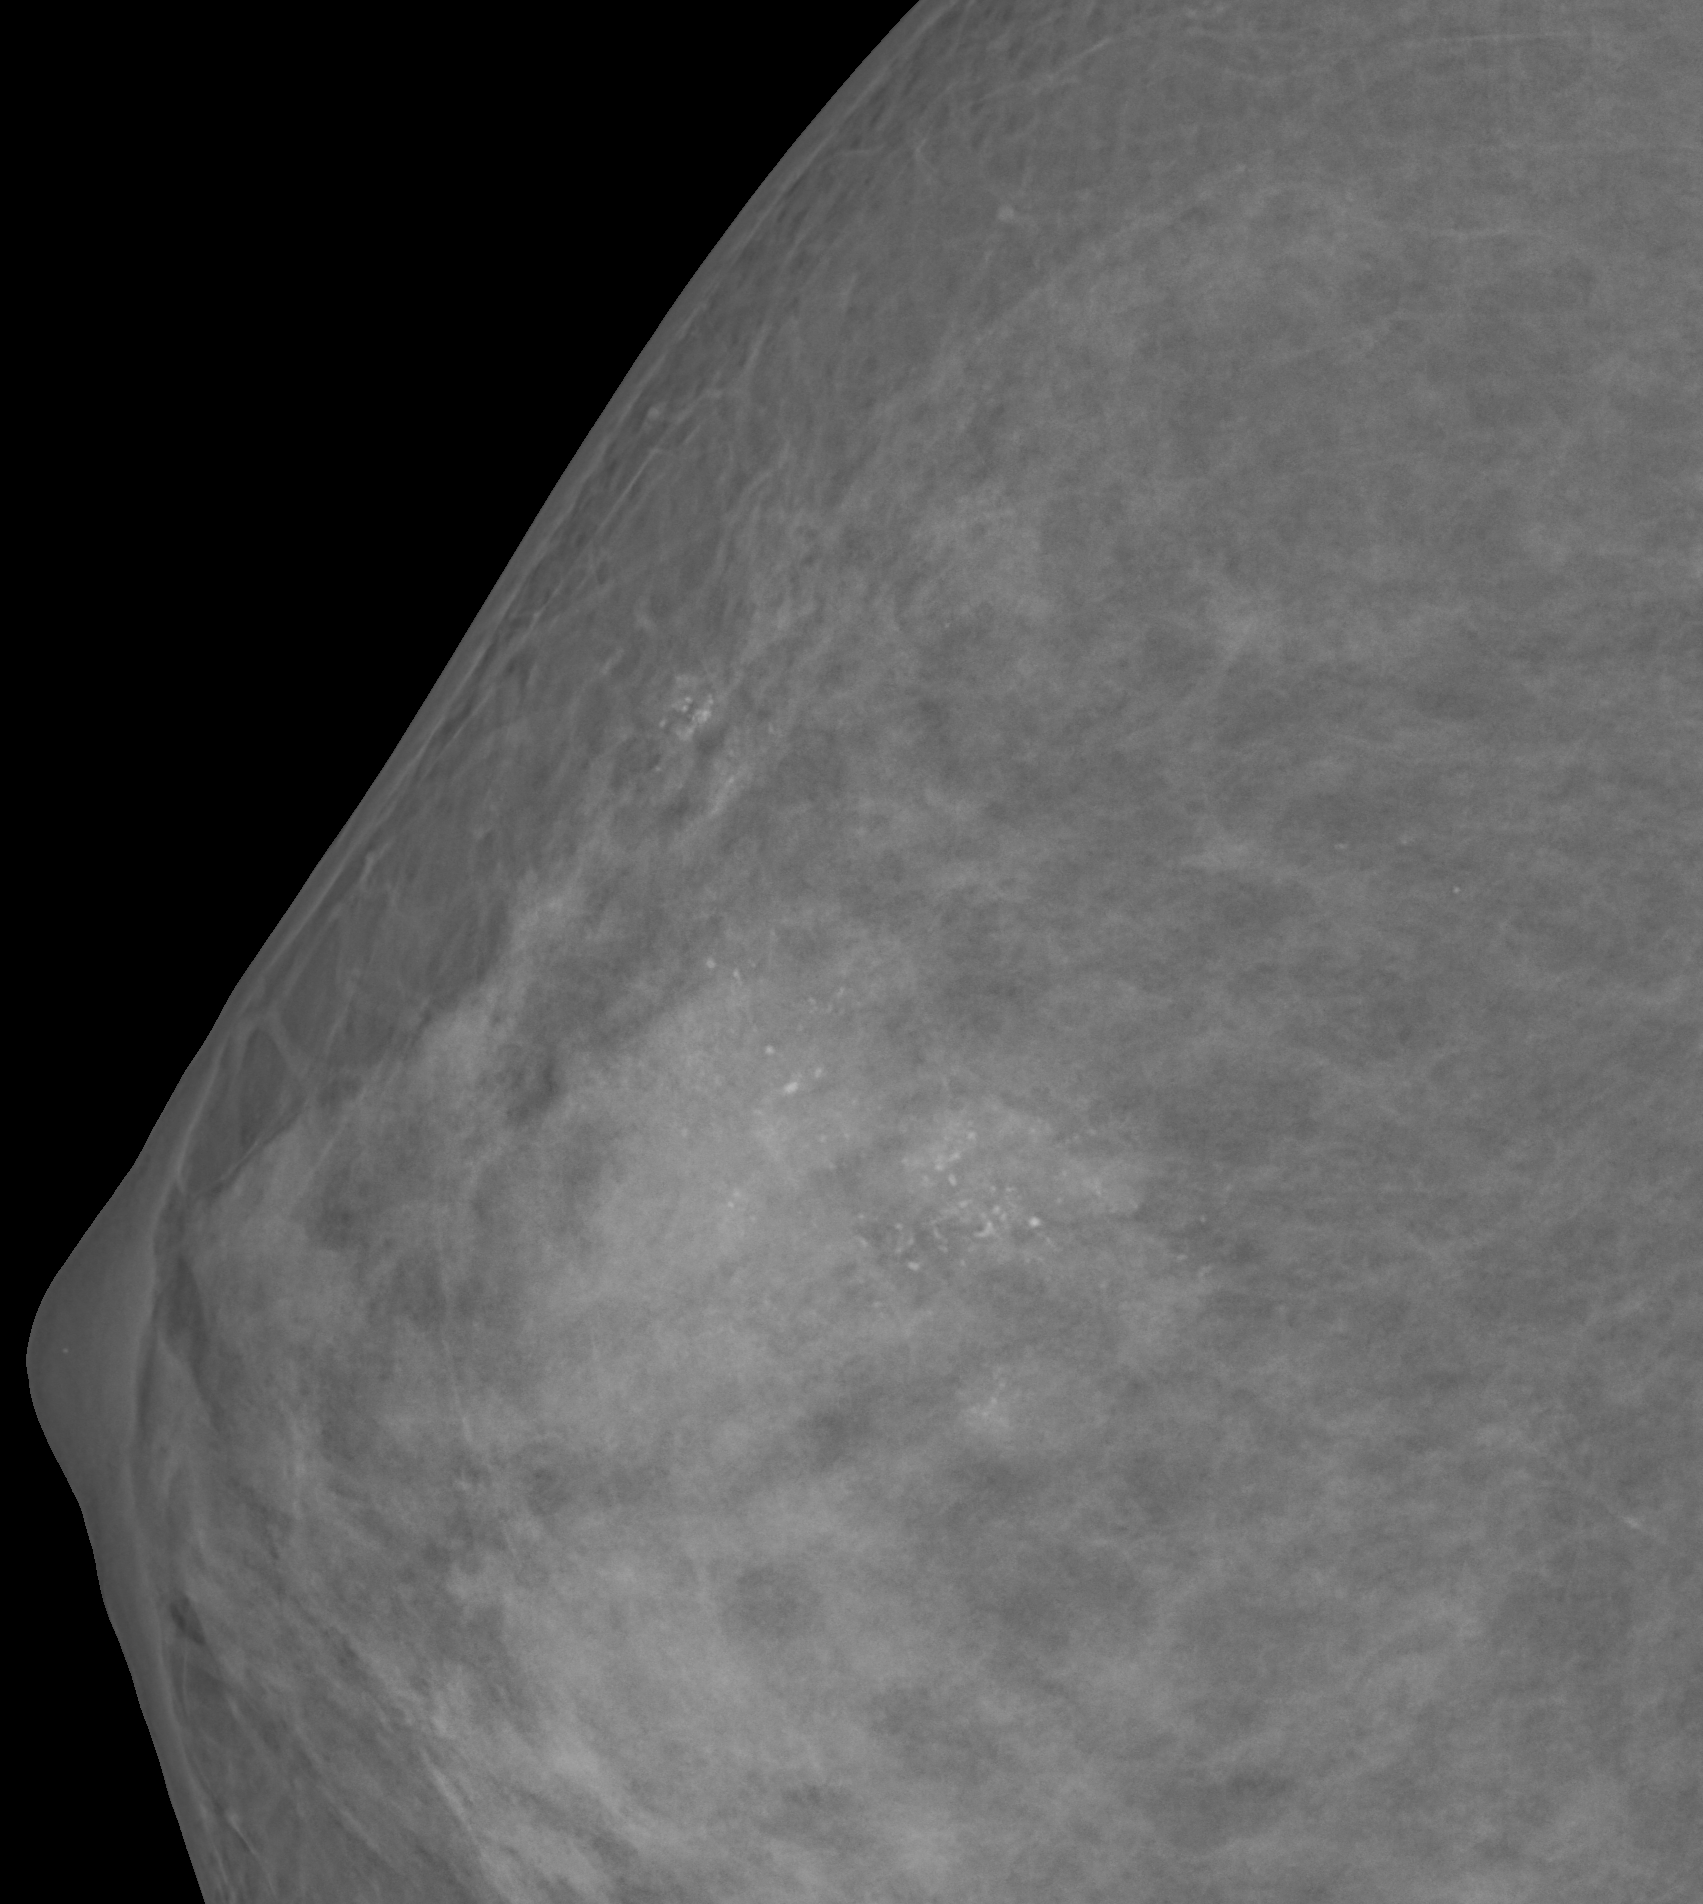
Close-up crop from a mammogram.
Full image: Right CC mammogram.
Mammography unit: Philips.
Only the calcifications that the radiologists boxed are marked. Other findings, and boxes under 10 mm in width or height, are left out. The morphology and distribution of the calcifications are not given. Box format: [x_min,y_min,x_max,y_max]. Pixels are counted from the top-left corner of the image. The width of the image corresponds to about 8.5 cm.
Marked calcifications: [580,628,1281,1523]
Box size (width x height): about 35 x 45 mm